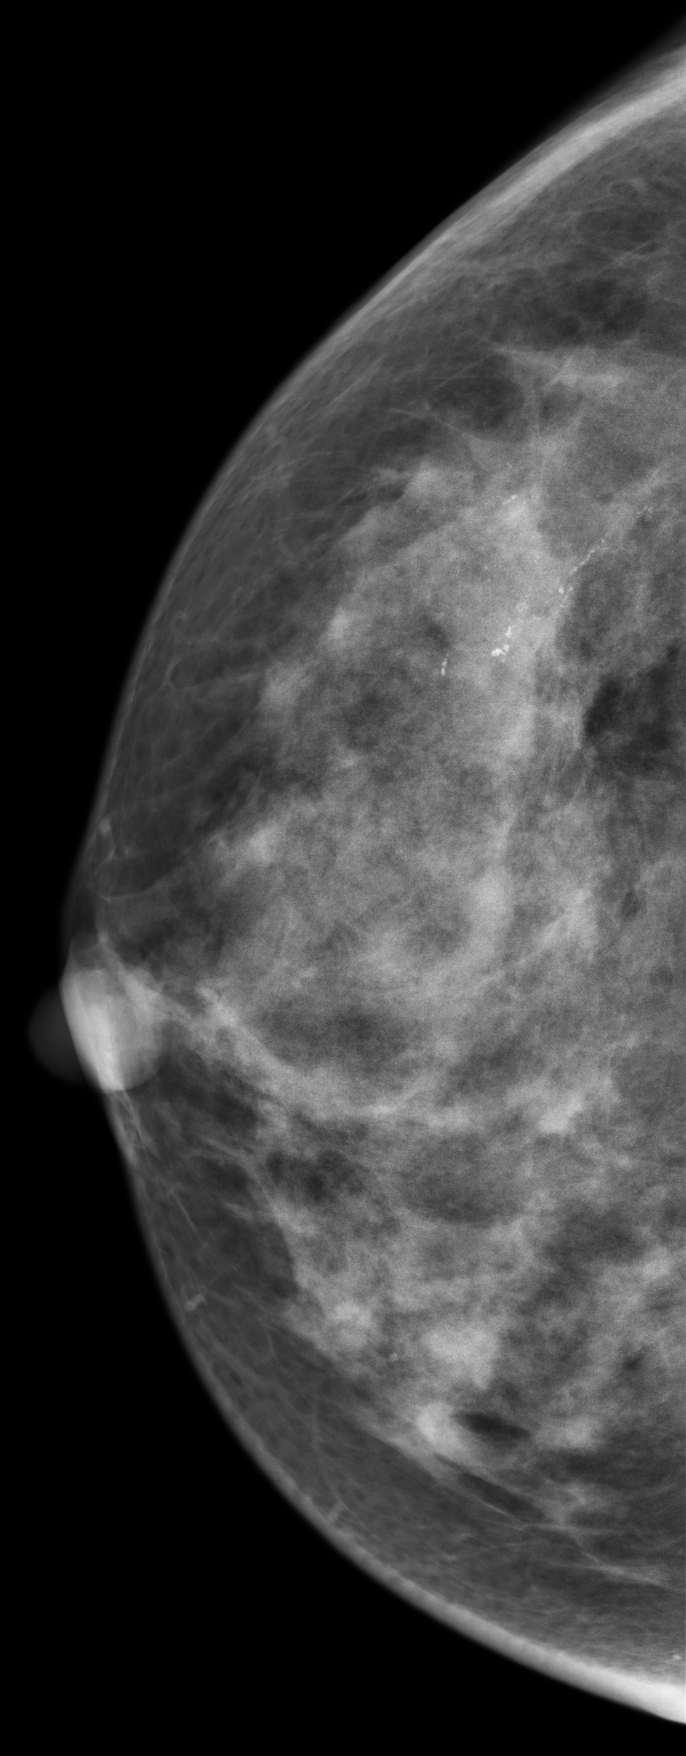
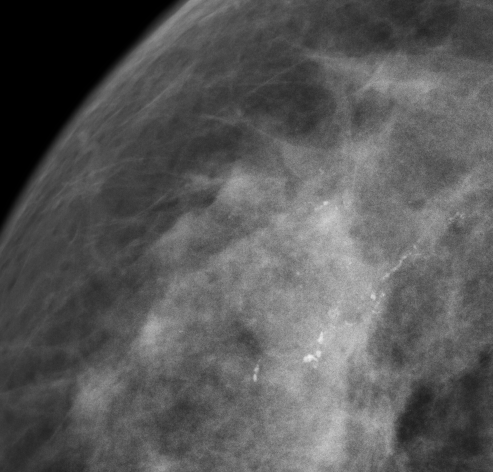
Examination: mammography. Right breast, craniocaudal (CC) view.
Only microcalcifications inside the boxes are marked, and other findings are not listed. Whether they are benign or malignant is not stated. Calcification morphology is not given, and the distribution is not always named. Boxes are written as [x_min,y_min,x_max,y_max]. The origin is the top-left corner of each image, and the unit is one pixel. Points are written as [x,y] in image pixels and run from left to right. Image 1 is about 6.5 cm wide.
{"image": 1, "finding": "microcalcifications", "boxes": [[419,479,660,690]], "box_sizes": ["23 x 20 mm"]}
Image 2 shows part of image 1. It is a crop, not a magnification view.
{"image": 2, "finding": "microcalcifications", "boxes": [[231,185,472,396]], "calcification_count": 19, "calcifications": [[255,378], [256,369], [298,273], [309,357], [315,367], [316,209], [319,352], [320,339], [325,203], [336,208], [346,323], [349,263], [372,296], [373,311], [383,294], [386,275], [395,268], [404,257], [414,246]]}